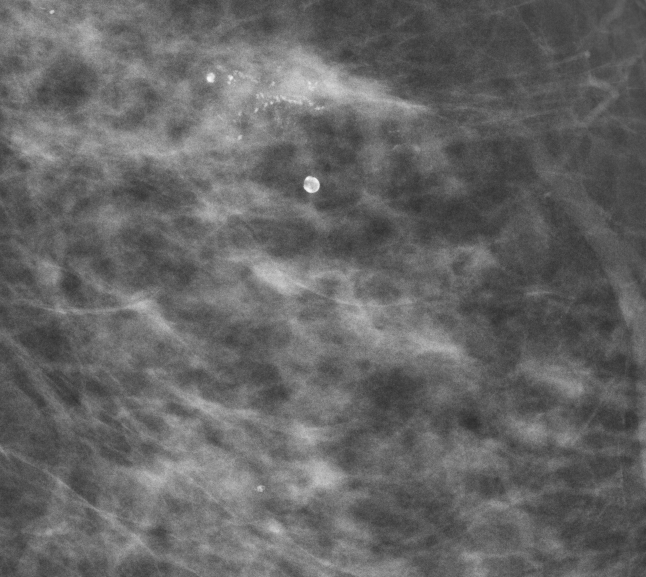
Close-up crop from a mammogram.
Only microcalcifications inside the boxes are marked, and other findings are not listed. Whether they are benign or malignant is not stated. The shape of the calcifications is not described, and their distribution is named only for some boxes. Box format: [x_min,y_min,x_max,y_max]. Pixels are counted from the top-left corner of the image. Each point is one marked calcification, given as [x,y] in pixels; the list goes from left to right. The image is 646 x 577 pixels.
The radiologists marked microcalcifications: [185,48,433,164].
19 individual microcalcifications are marked: [209,78], [231,77], [239,113], [239,137], [241,74], [251,78], [256,109], [262,95], [266,104], [271,102], [273,83], [276,97], [283,97], [290,100], [294,101], [309,83], [310,103], [318,108], [396,146].